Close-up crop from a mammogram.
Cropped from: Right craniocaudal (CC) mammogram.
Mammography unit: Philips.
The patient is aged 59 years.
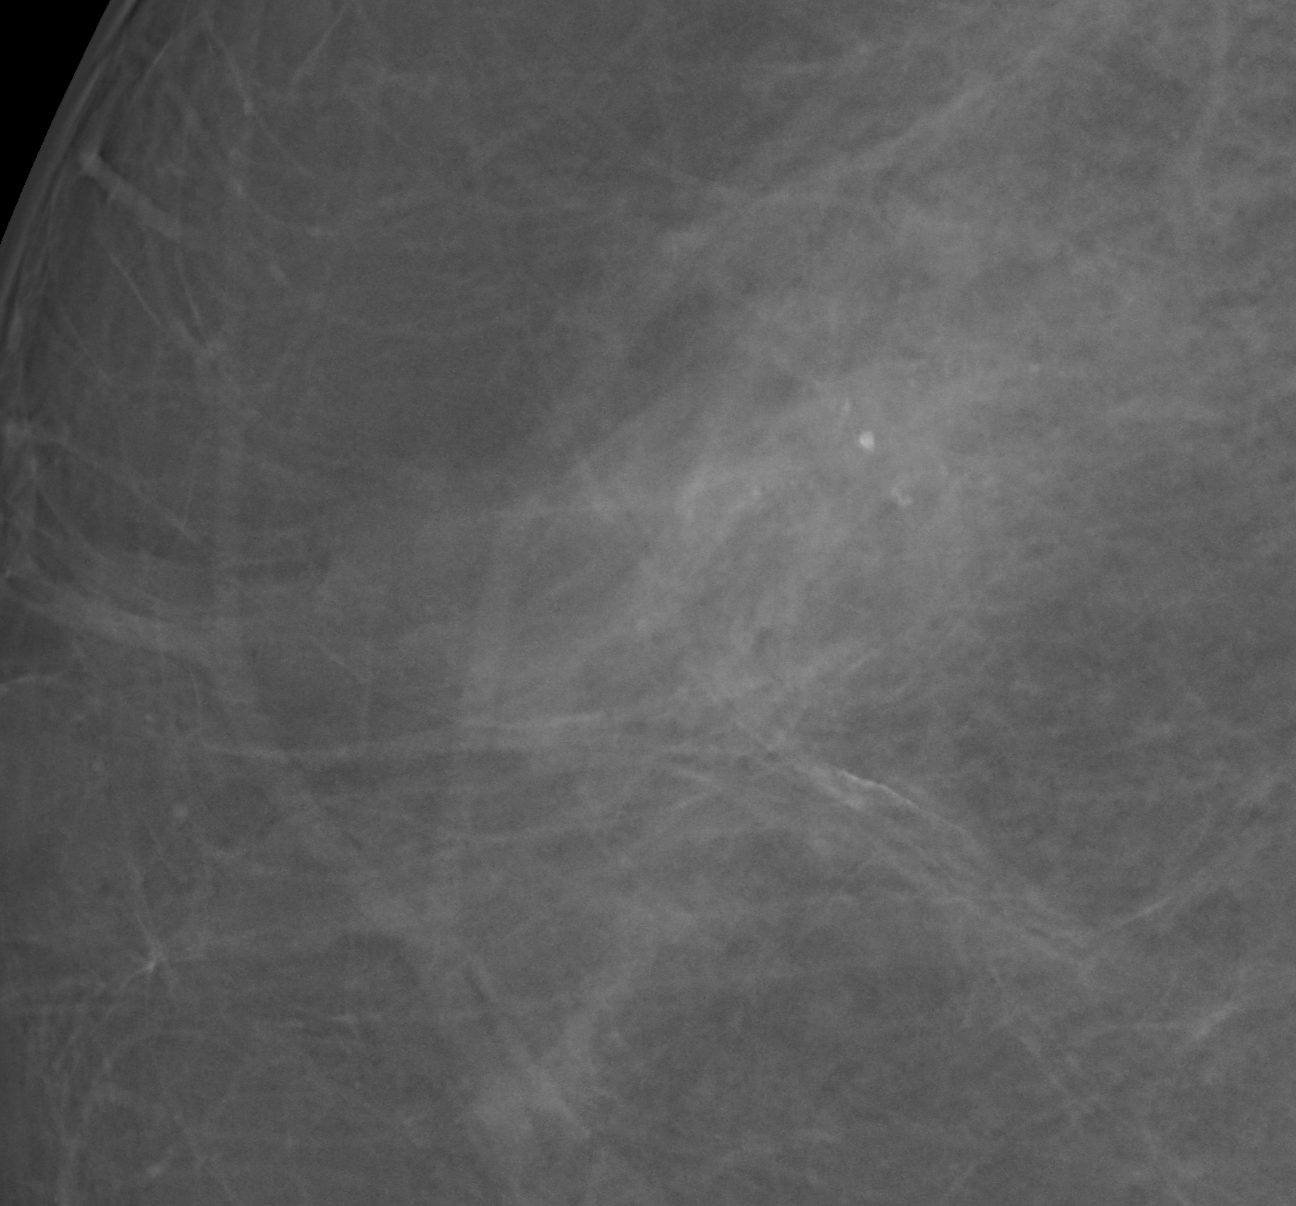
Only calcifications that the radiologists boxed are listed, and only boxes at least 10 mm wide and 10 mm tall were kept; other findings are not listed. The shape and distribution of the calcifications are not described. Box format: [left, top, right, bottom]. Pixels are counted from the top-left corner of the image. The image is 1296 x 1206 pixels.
Calcifications are marked (one box): [786, 315, 1120, 550].